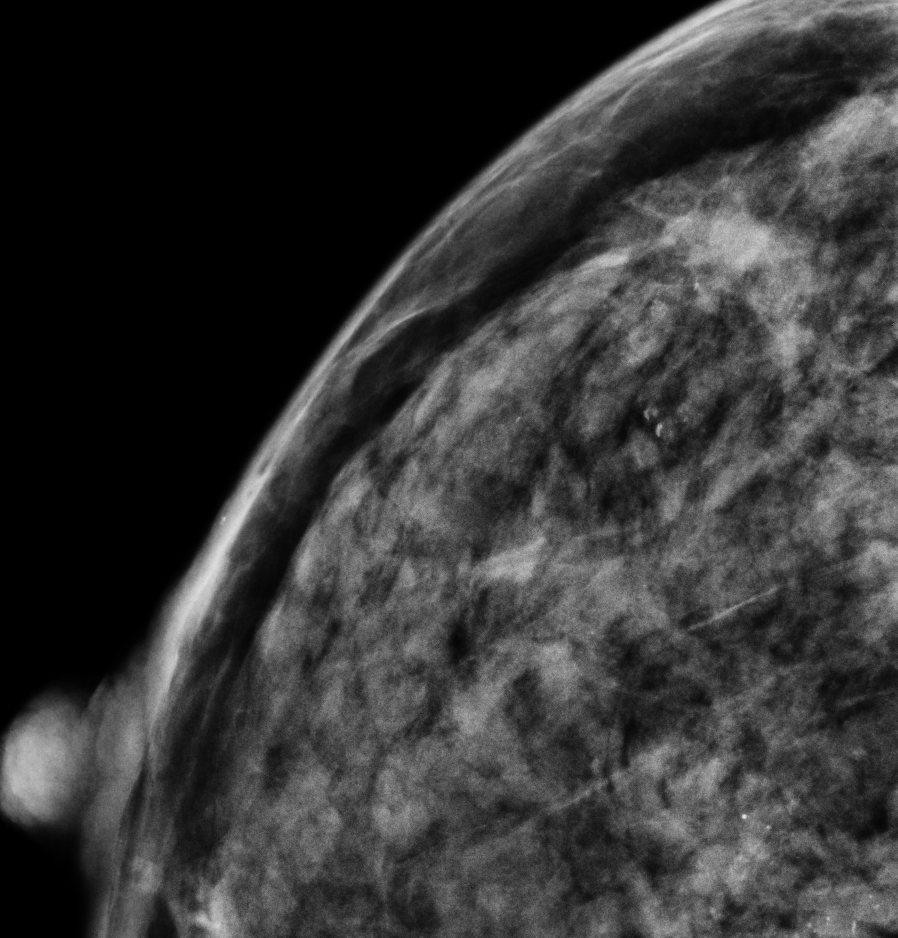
Part of a mammogram, cropped from the full view.
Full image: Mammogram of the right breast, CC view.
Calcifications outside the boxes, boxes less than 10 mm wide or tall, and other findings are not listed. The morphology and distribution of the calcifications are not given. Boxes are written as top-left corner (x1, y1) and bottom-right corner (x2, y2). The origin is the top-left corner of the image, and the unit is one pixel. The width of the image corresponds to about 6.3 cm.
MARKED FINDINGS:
In the image, one box marks microcalcifications, at (x1=600, y1=174, x2=881, y2=536).
Size of the box: about 20 x 25 mm (width x height).